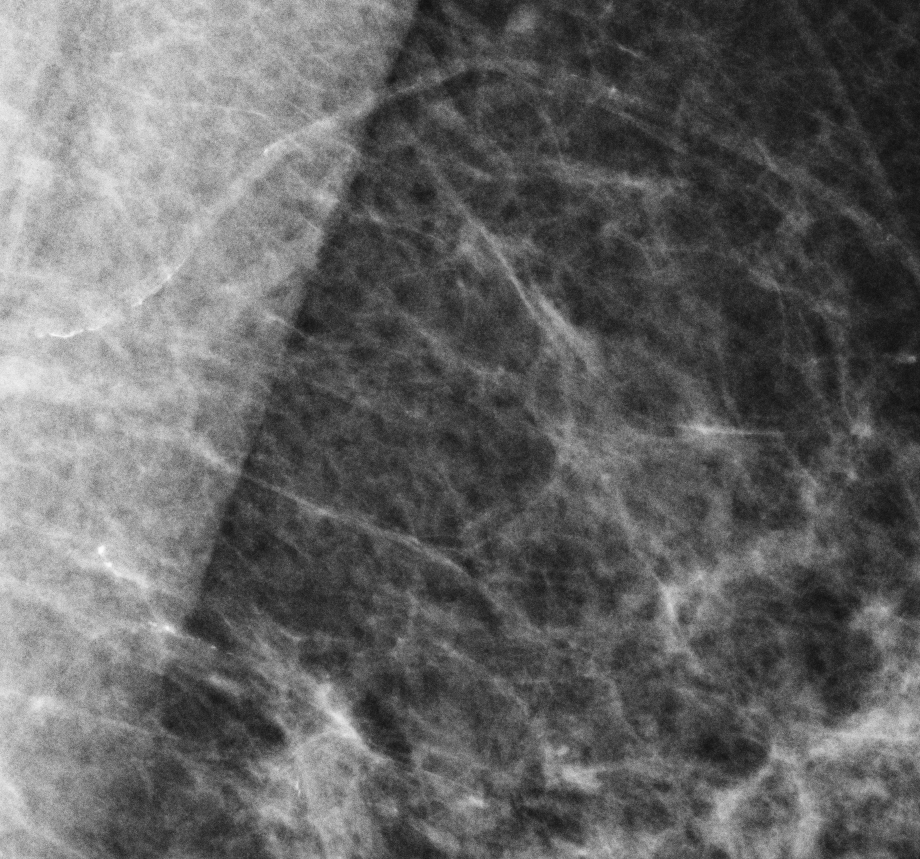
Cropped detail of a digital mammogram.
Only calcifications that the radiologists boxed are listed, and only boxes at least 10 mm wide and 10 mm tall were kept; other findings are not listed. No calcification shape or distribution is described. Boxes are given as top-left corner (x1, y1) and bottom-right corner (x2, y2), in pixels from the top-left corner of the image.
{"finding": "calcifications", "boxes": [{"x1": 74, "y1": 537, "x2": 294, "y2": 695}]}